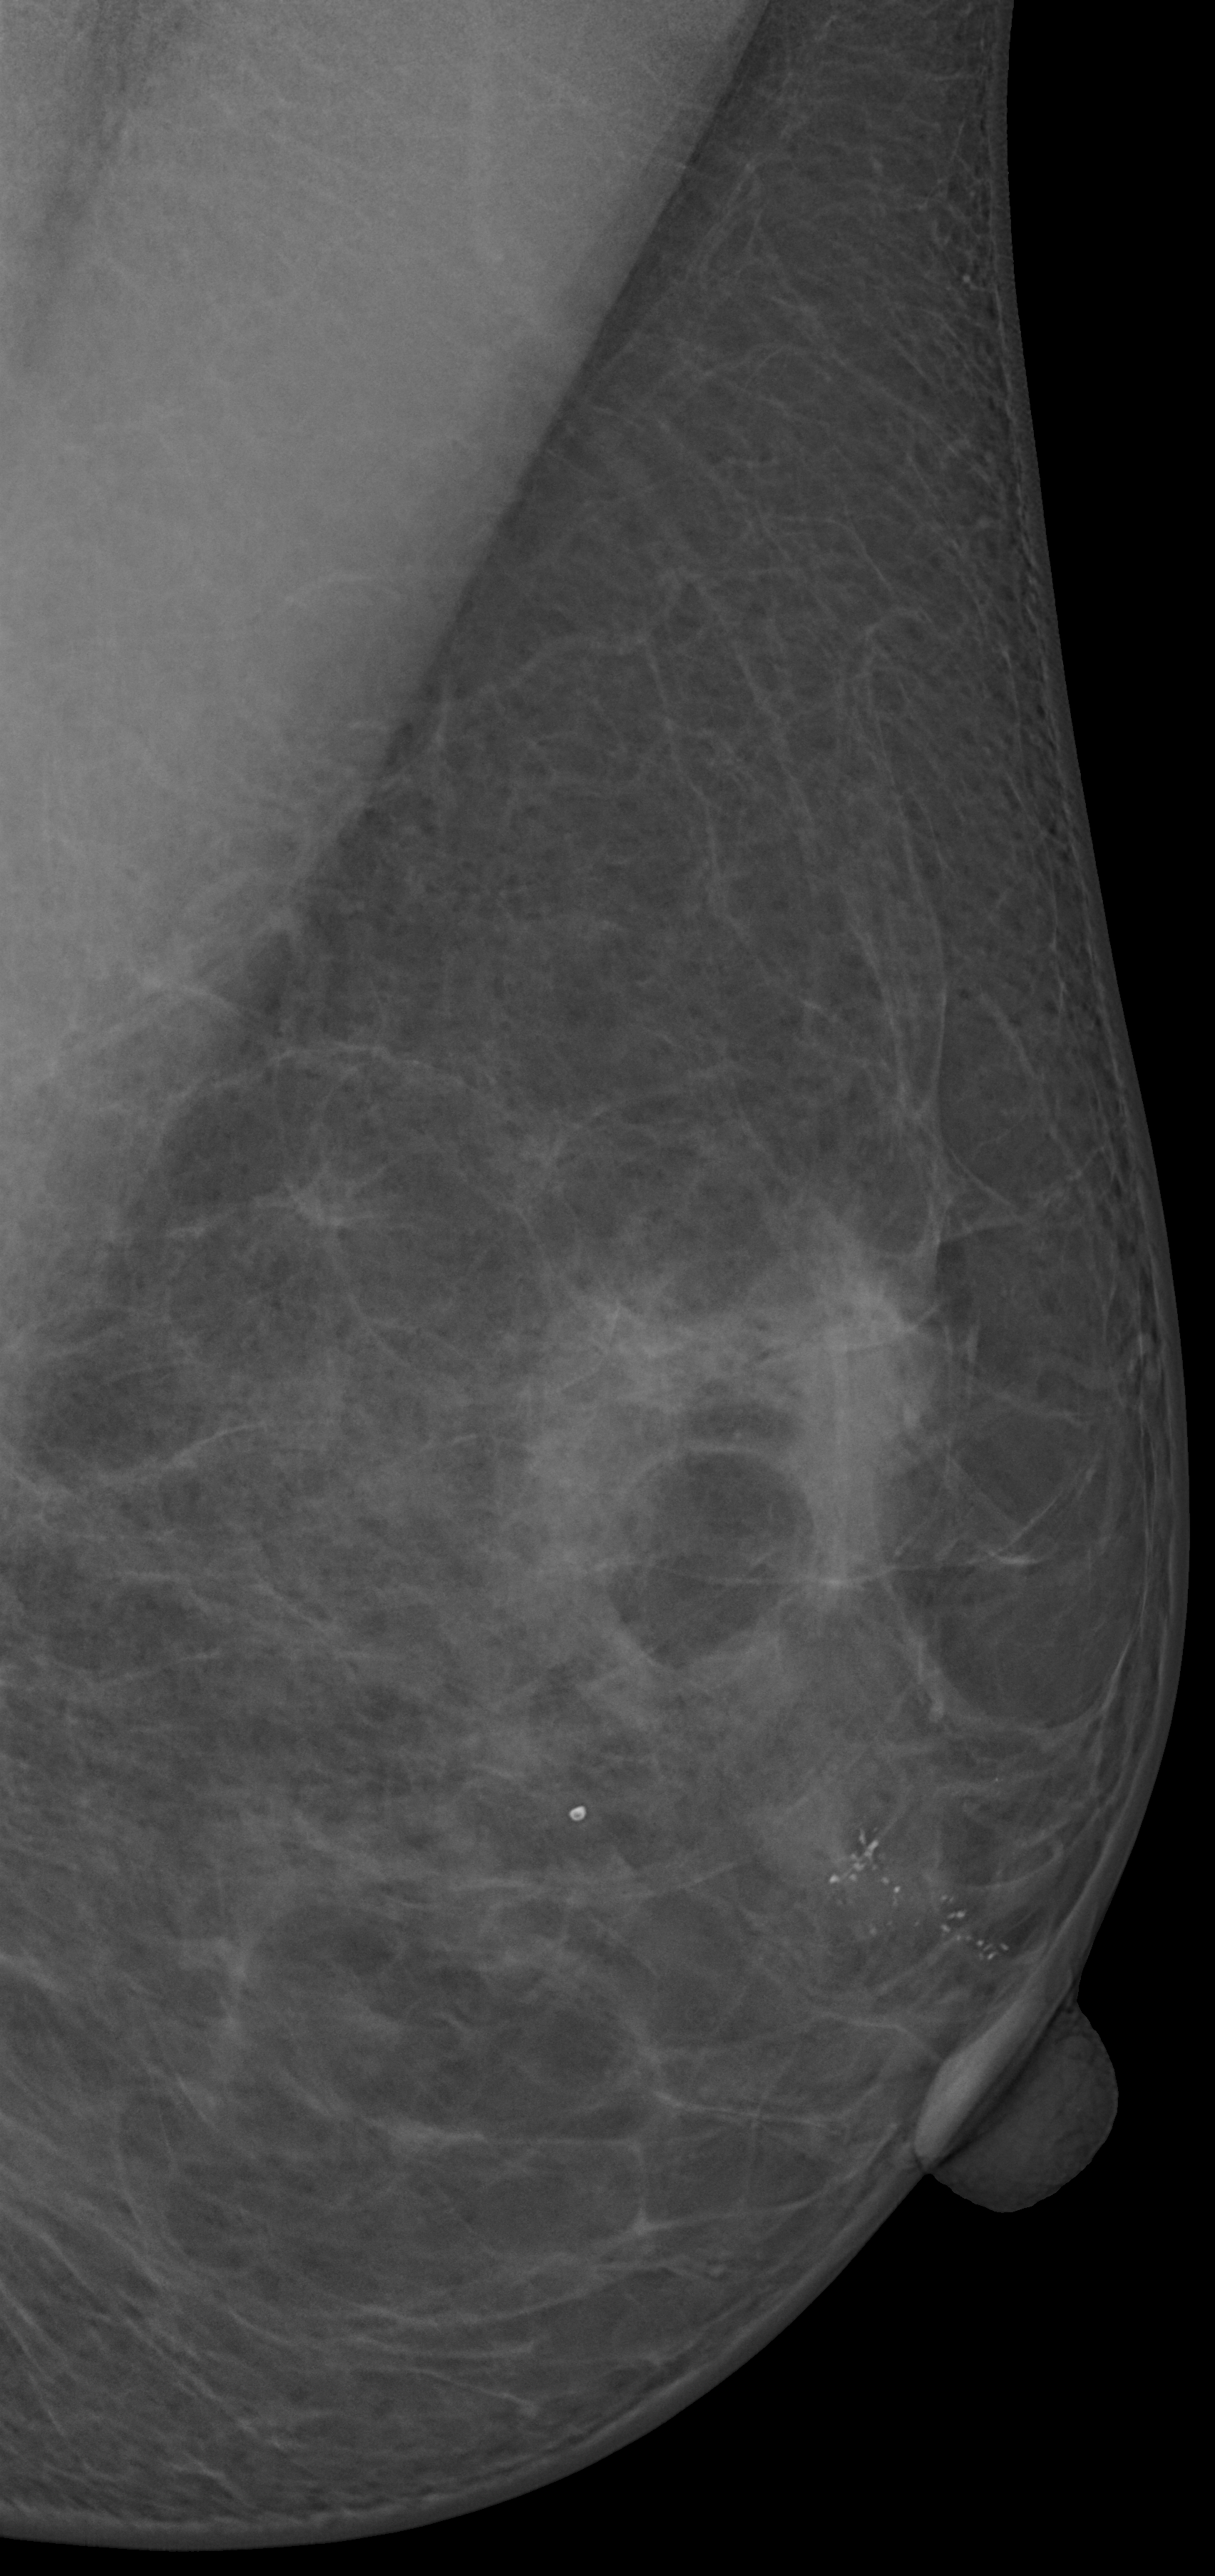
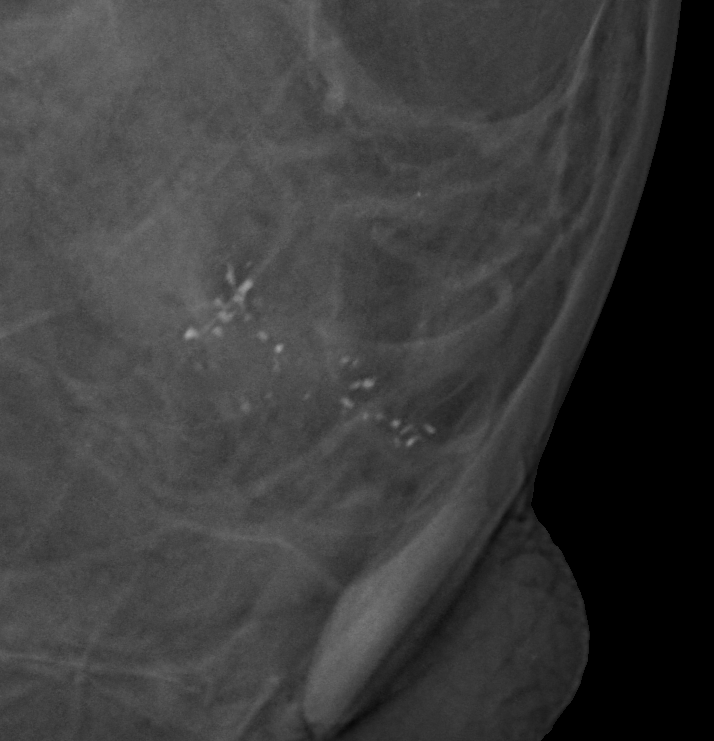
Mediolateral oblique (MLO) view, left breast, digital mammogram.
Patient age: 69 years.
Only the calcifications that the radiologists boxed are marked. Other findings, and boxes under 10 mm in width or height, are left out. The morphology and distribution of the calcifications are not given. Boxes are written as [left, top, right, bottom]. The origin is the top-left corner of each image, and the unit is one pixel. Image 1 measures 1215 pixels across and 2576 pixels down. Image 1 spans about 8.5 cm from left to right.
The radiologists marked calcifications in image 1: [829, 1819, 1020, 1980].
Size of the box: about 13 x 11 mm (width x height).
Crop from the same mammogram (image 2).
The marked calcifications lie within [183, 250, 451, 476] in image 2.